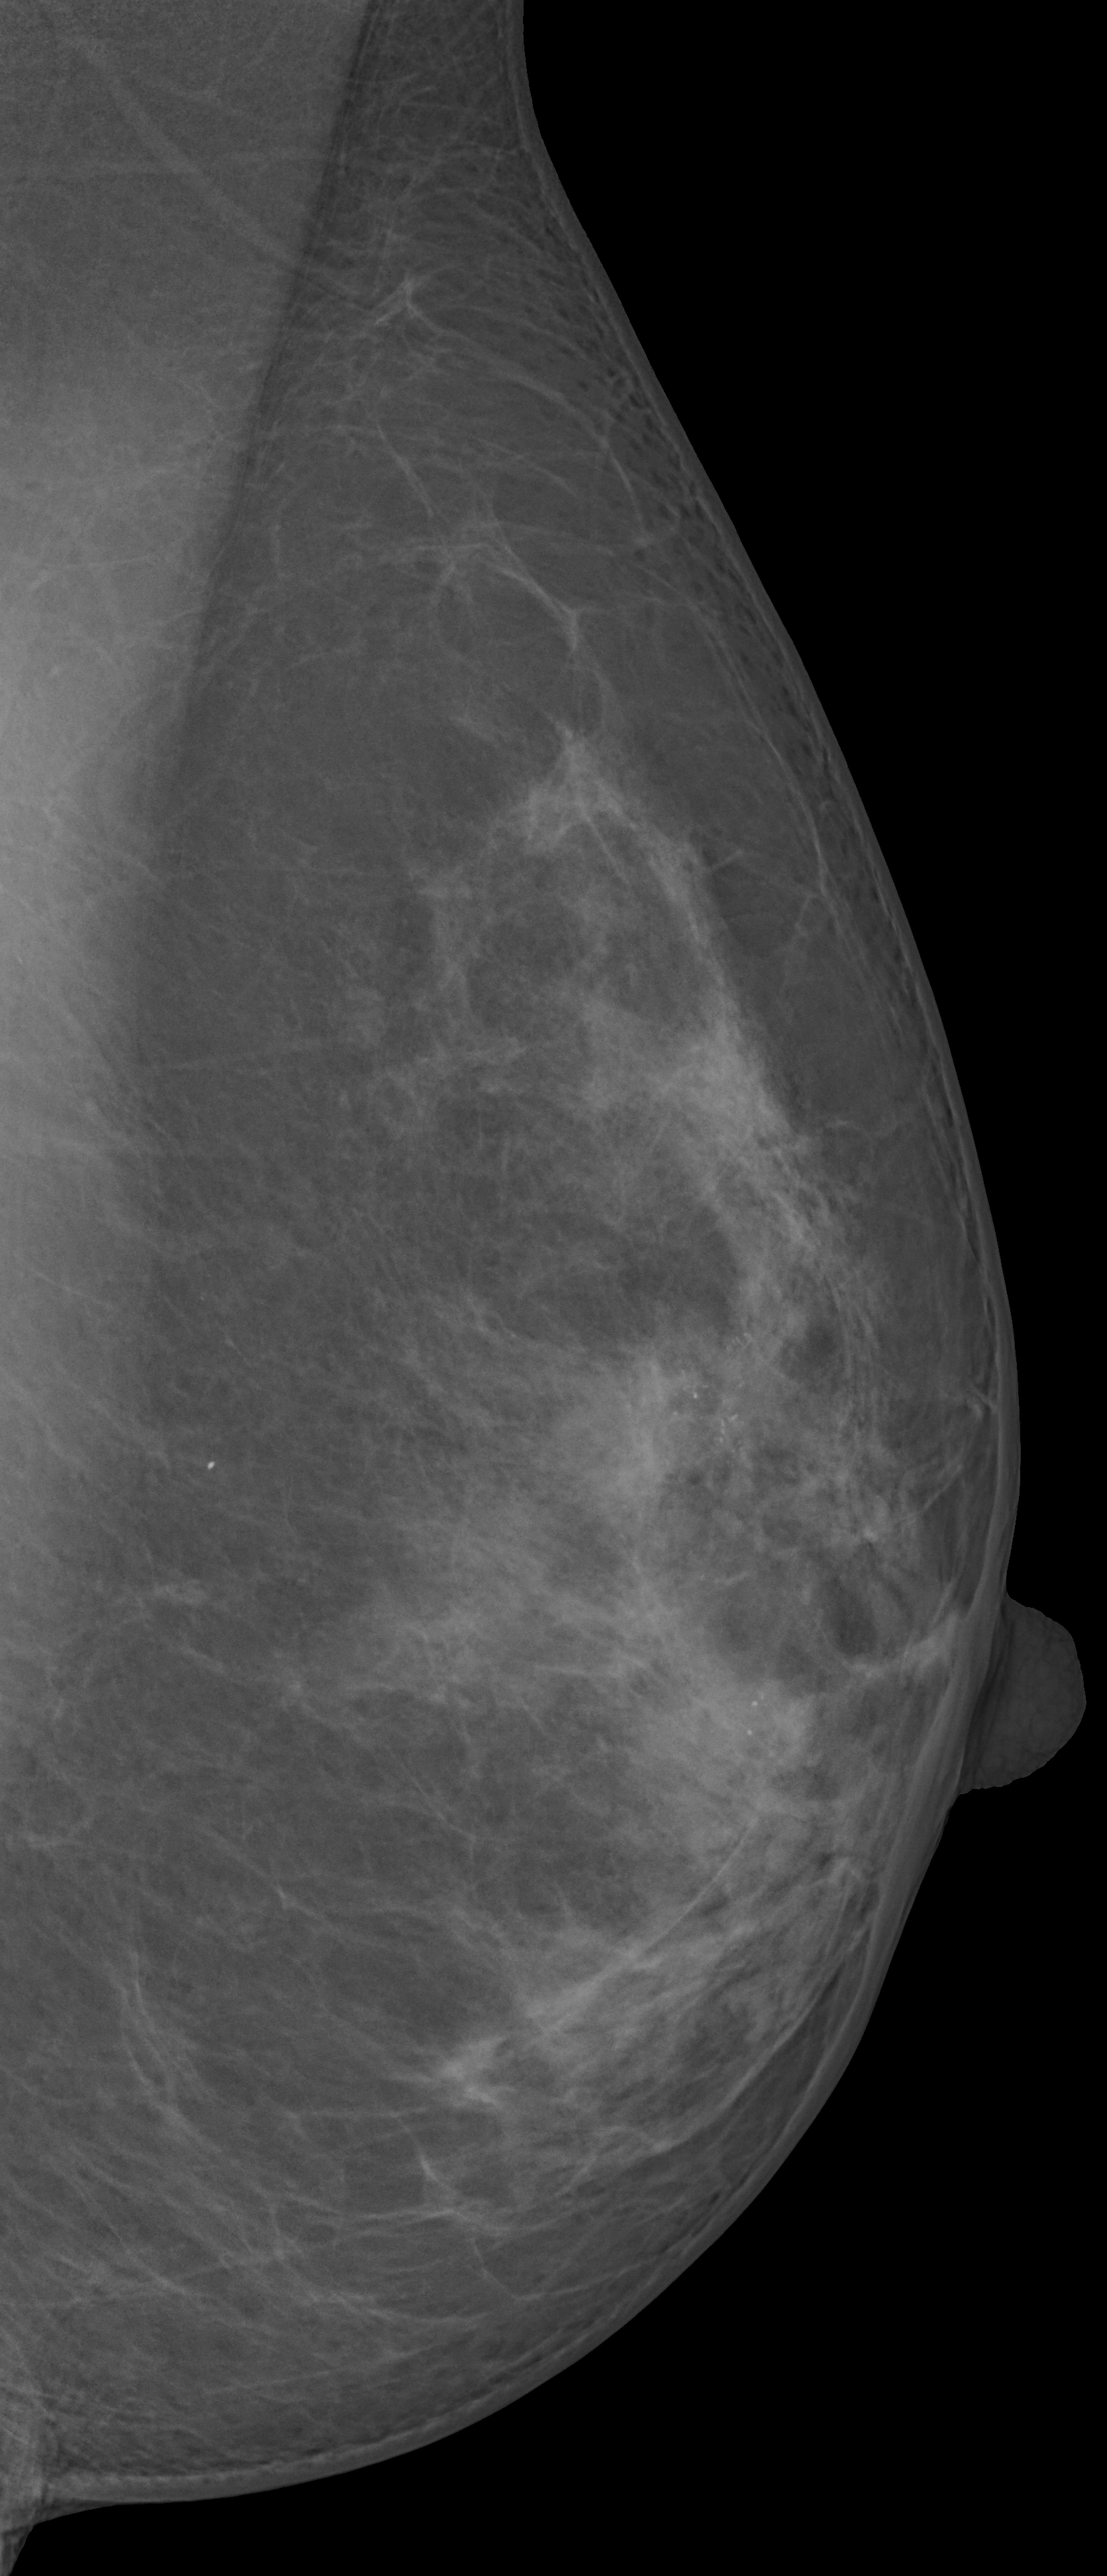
Digital mammography, left breast, MLO projection.
The image comes from a Philips system.
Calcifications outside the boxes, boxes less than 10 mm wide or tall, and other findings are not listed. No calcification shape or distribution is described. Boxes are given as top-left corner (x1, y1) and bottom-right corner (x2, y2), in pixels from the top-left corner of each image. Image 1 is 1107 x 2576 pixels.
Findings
Microcalcifications are marked in image 1 (one box): (x1=593, y1=1306, x2=887, y2=1819).
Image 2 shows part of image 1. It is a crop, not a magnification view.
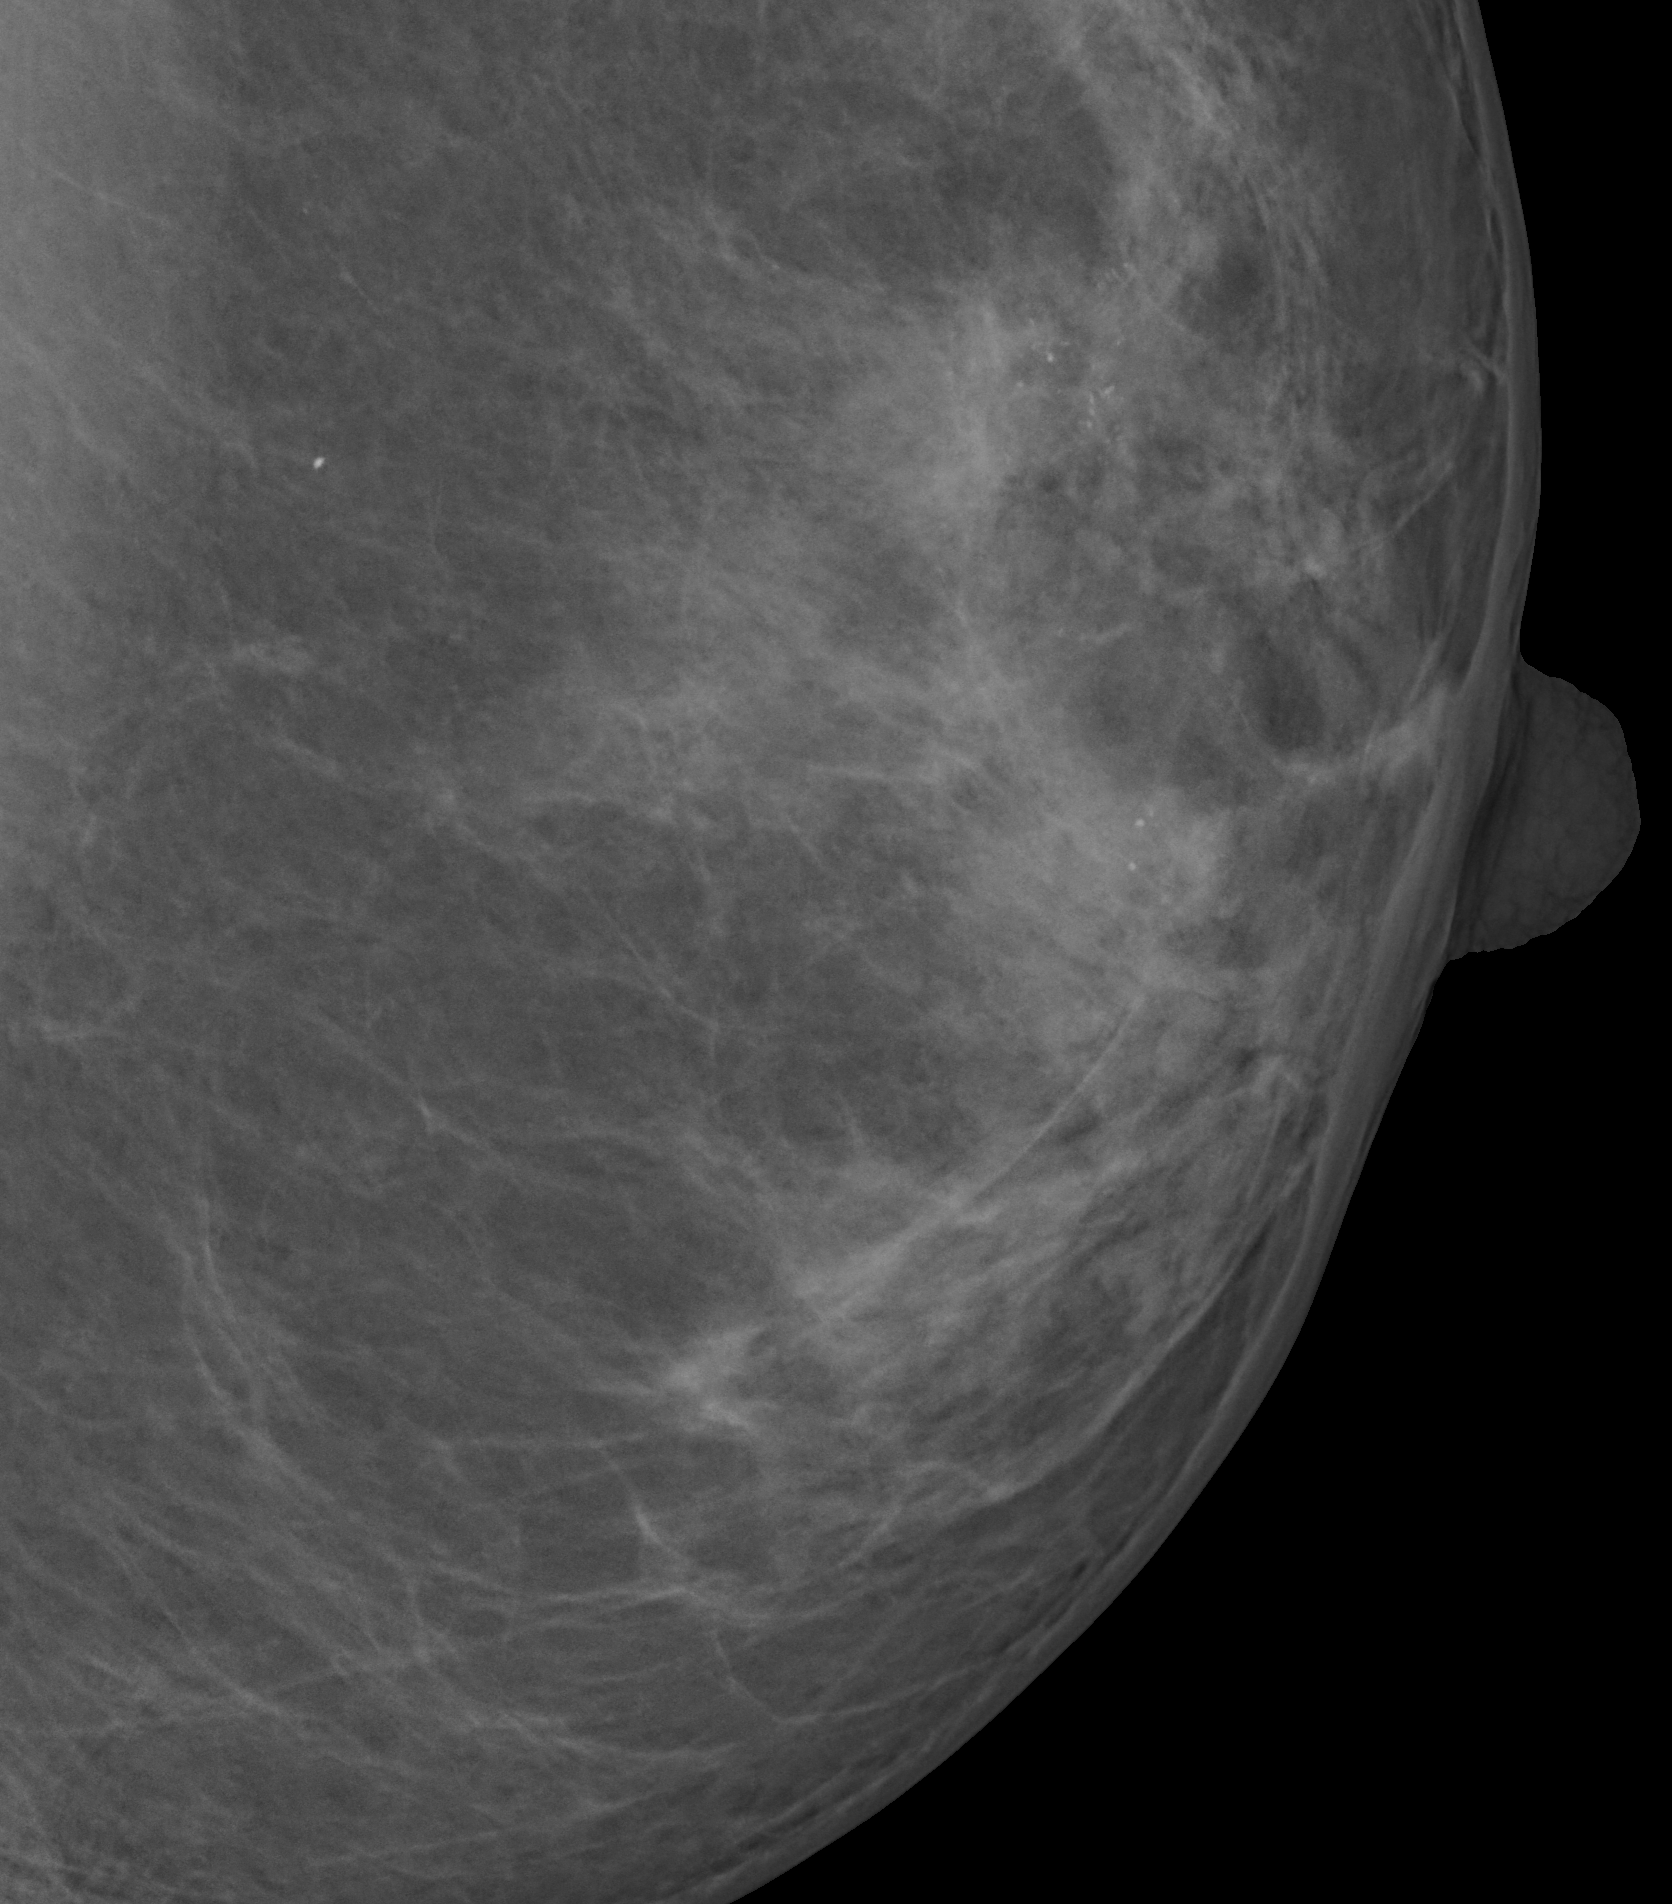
Within this crop (image 2) the box around the marked calcifications lies at (x1=895, y1=222, x2=1339, y2=997).